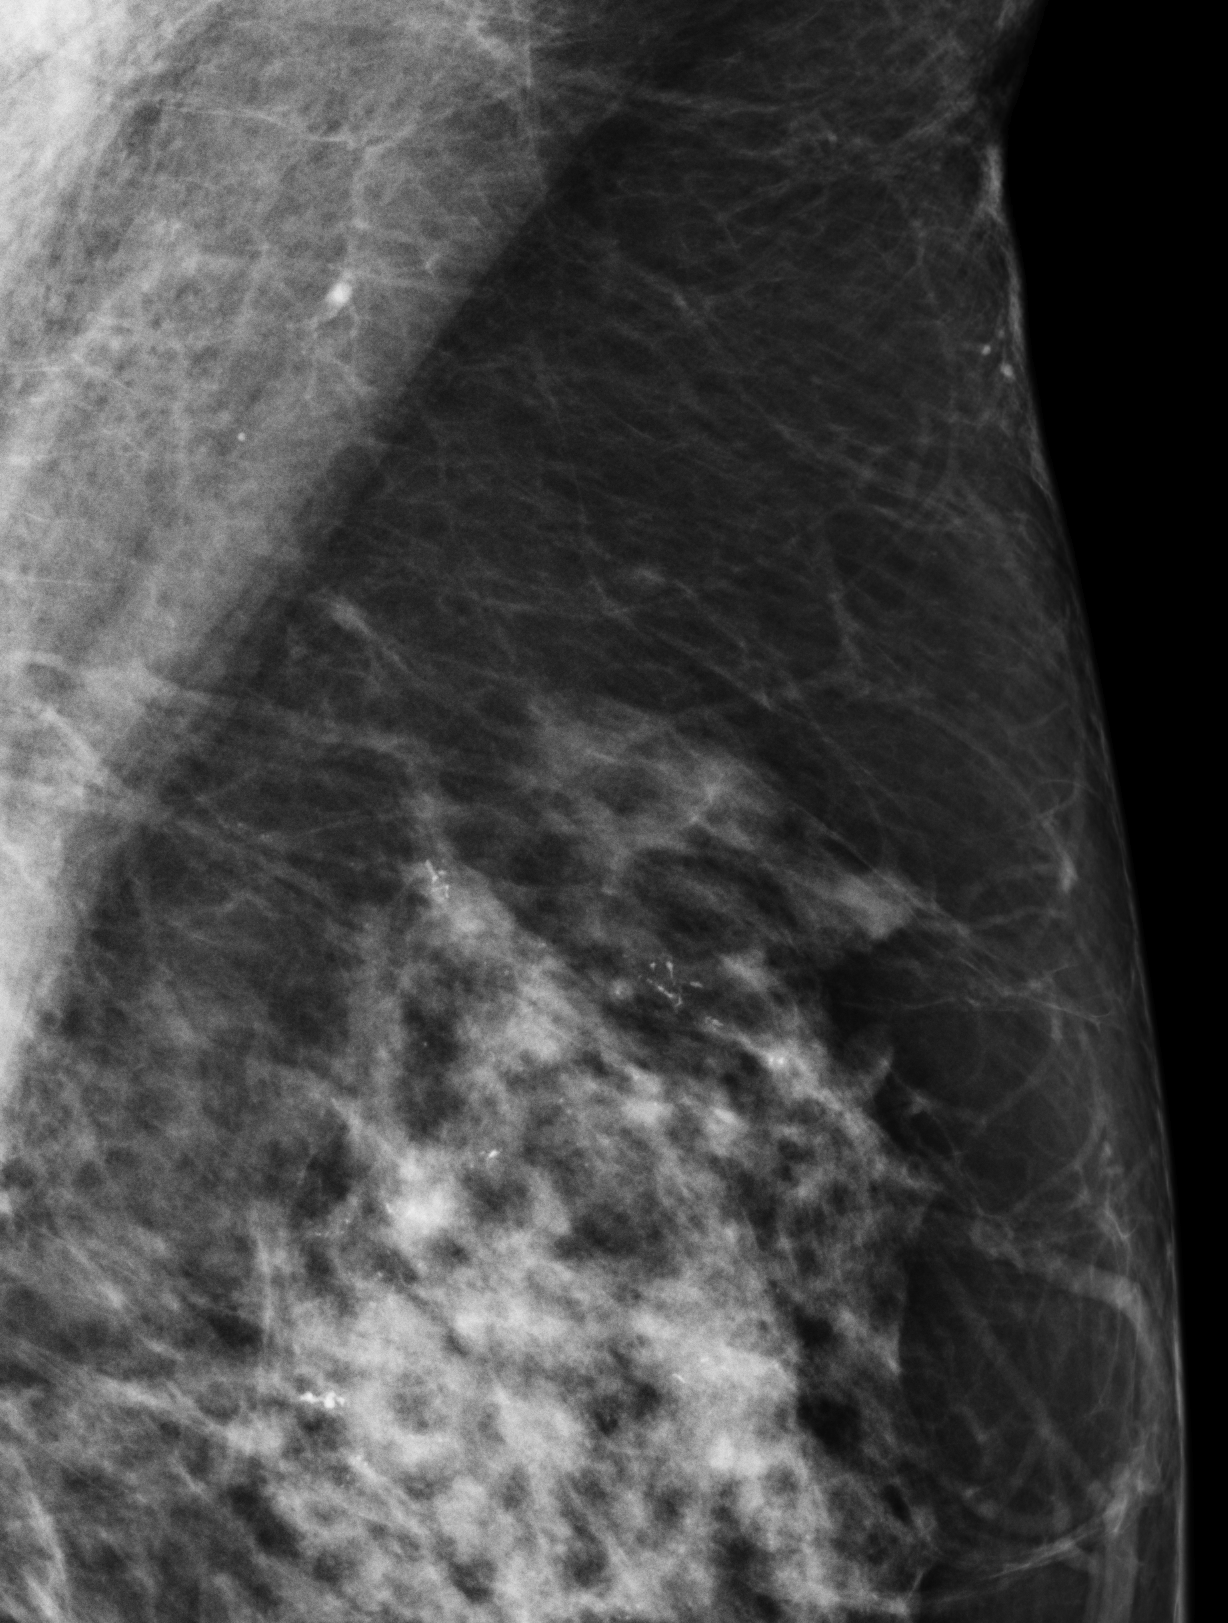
Part of a mammogram, cropped from the full view.
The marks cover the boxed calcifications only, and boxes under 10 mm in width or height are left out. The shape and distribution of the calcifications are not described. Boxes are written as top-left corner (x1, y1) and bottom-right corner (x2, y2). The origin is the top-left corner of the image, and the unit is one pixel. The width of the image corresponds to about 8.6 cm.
Microcalcifications are marked (one box): {"x1": 214, "y1": 835, "x2": 831, "y2": 1452}.
The box measures about 43 x 43 mm (width x height).